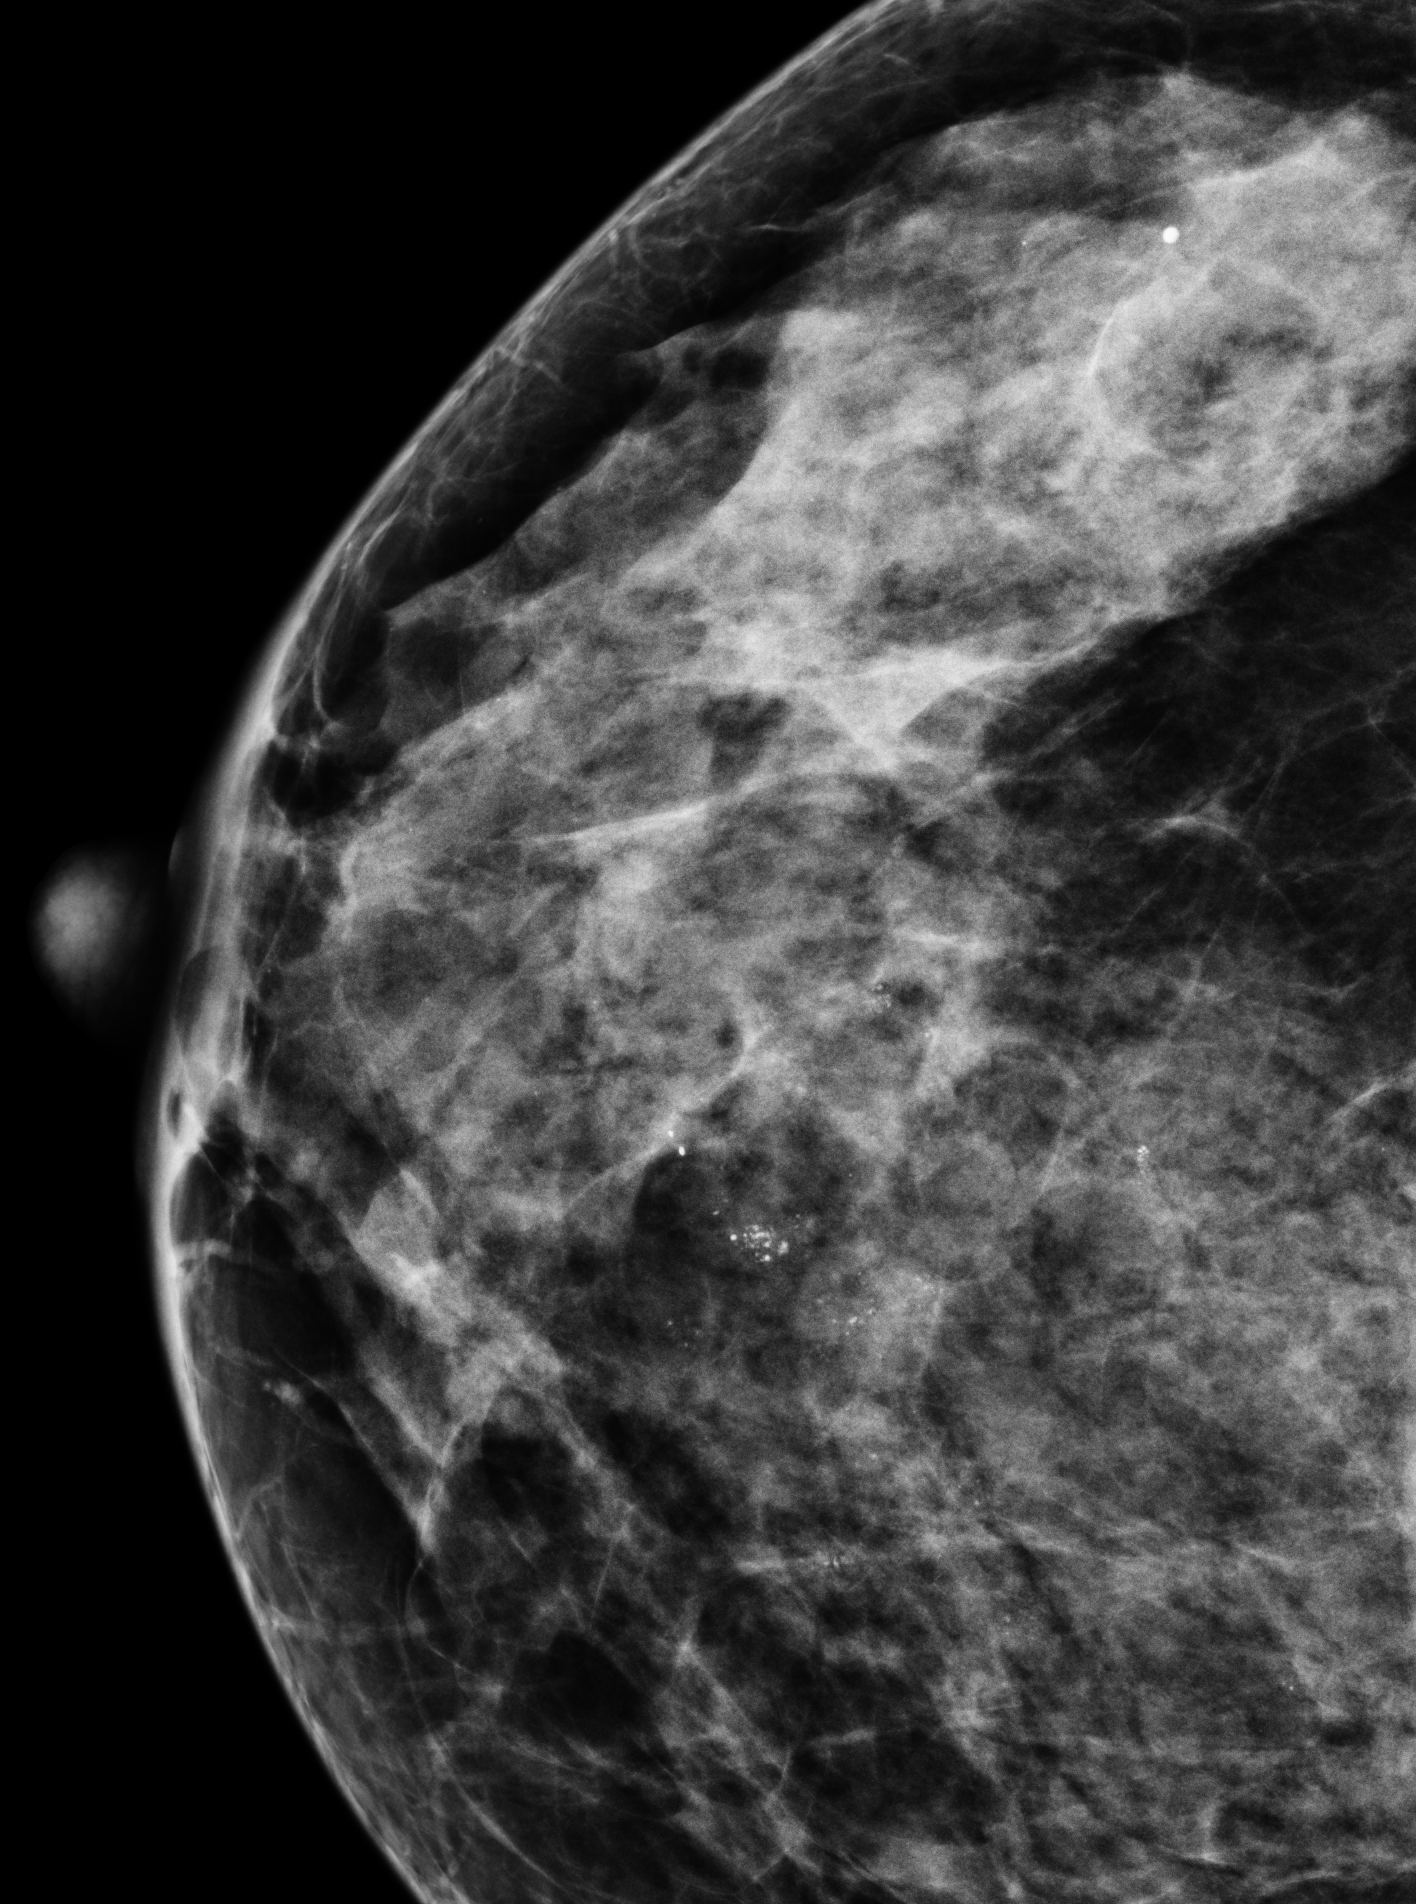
Part of a mammogram, cropped from the full view.
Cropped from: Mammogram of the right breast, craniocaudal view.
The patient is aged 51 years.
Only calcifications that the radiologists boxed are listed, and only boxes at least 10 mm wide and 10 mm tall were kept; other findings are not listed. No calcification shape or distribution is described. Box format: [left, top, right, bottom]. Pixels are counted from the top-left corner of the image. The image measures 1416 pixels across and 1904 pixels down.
{"finding": "calcifications", "boxes": [[666, 1088, 1061, 1652]]}